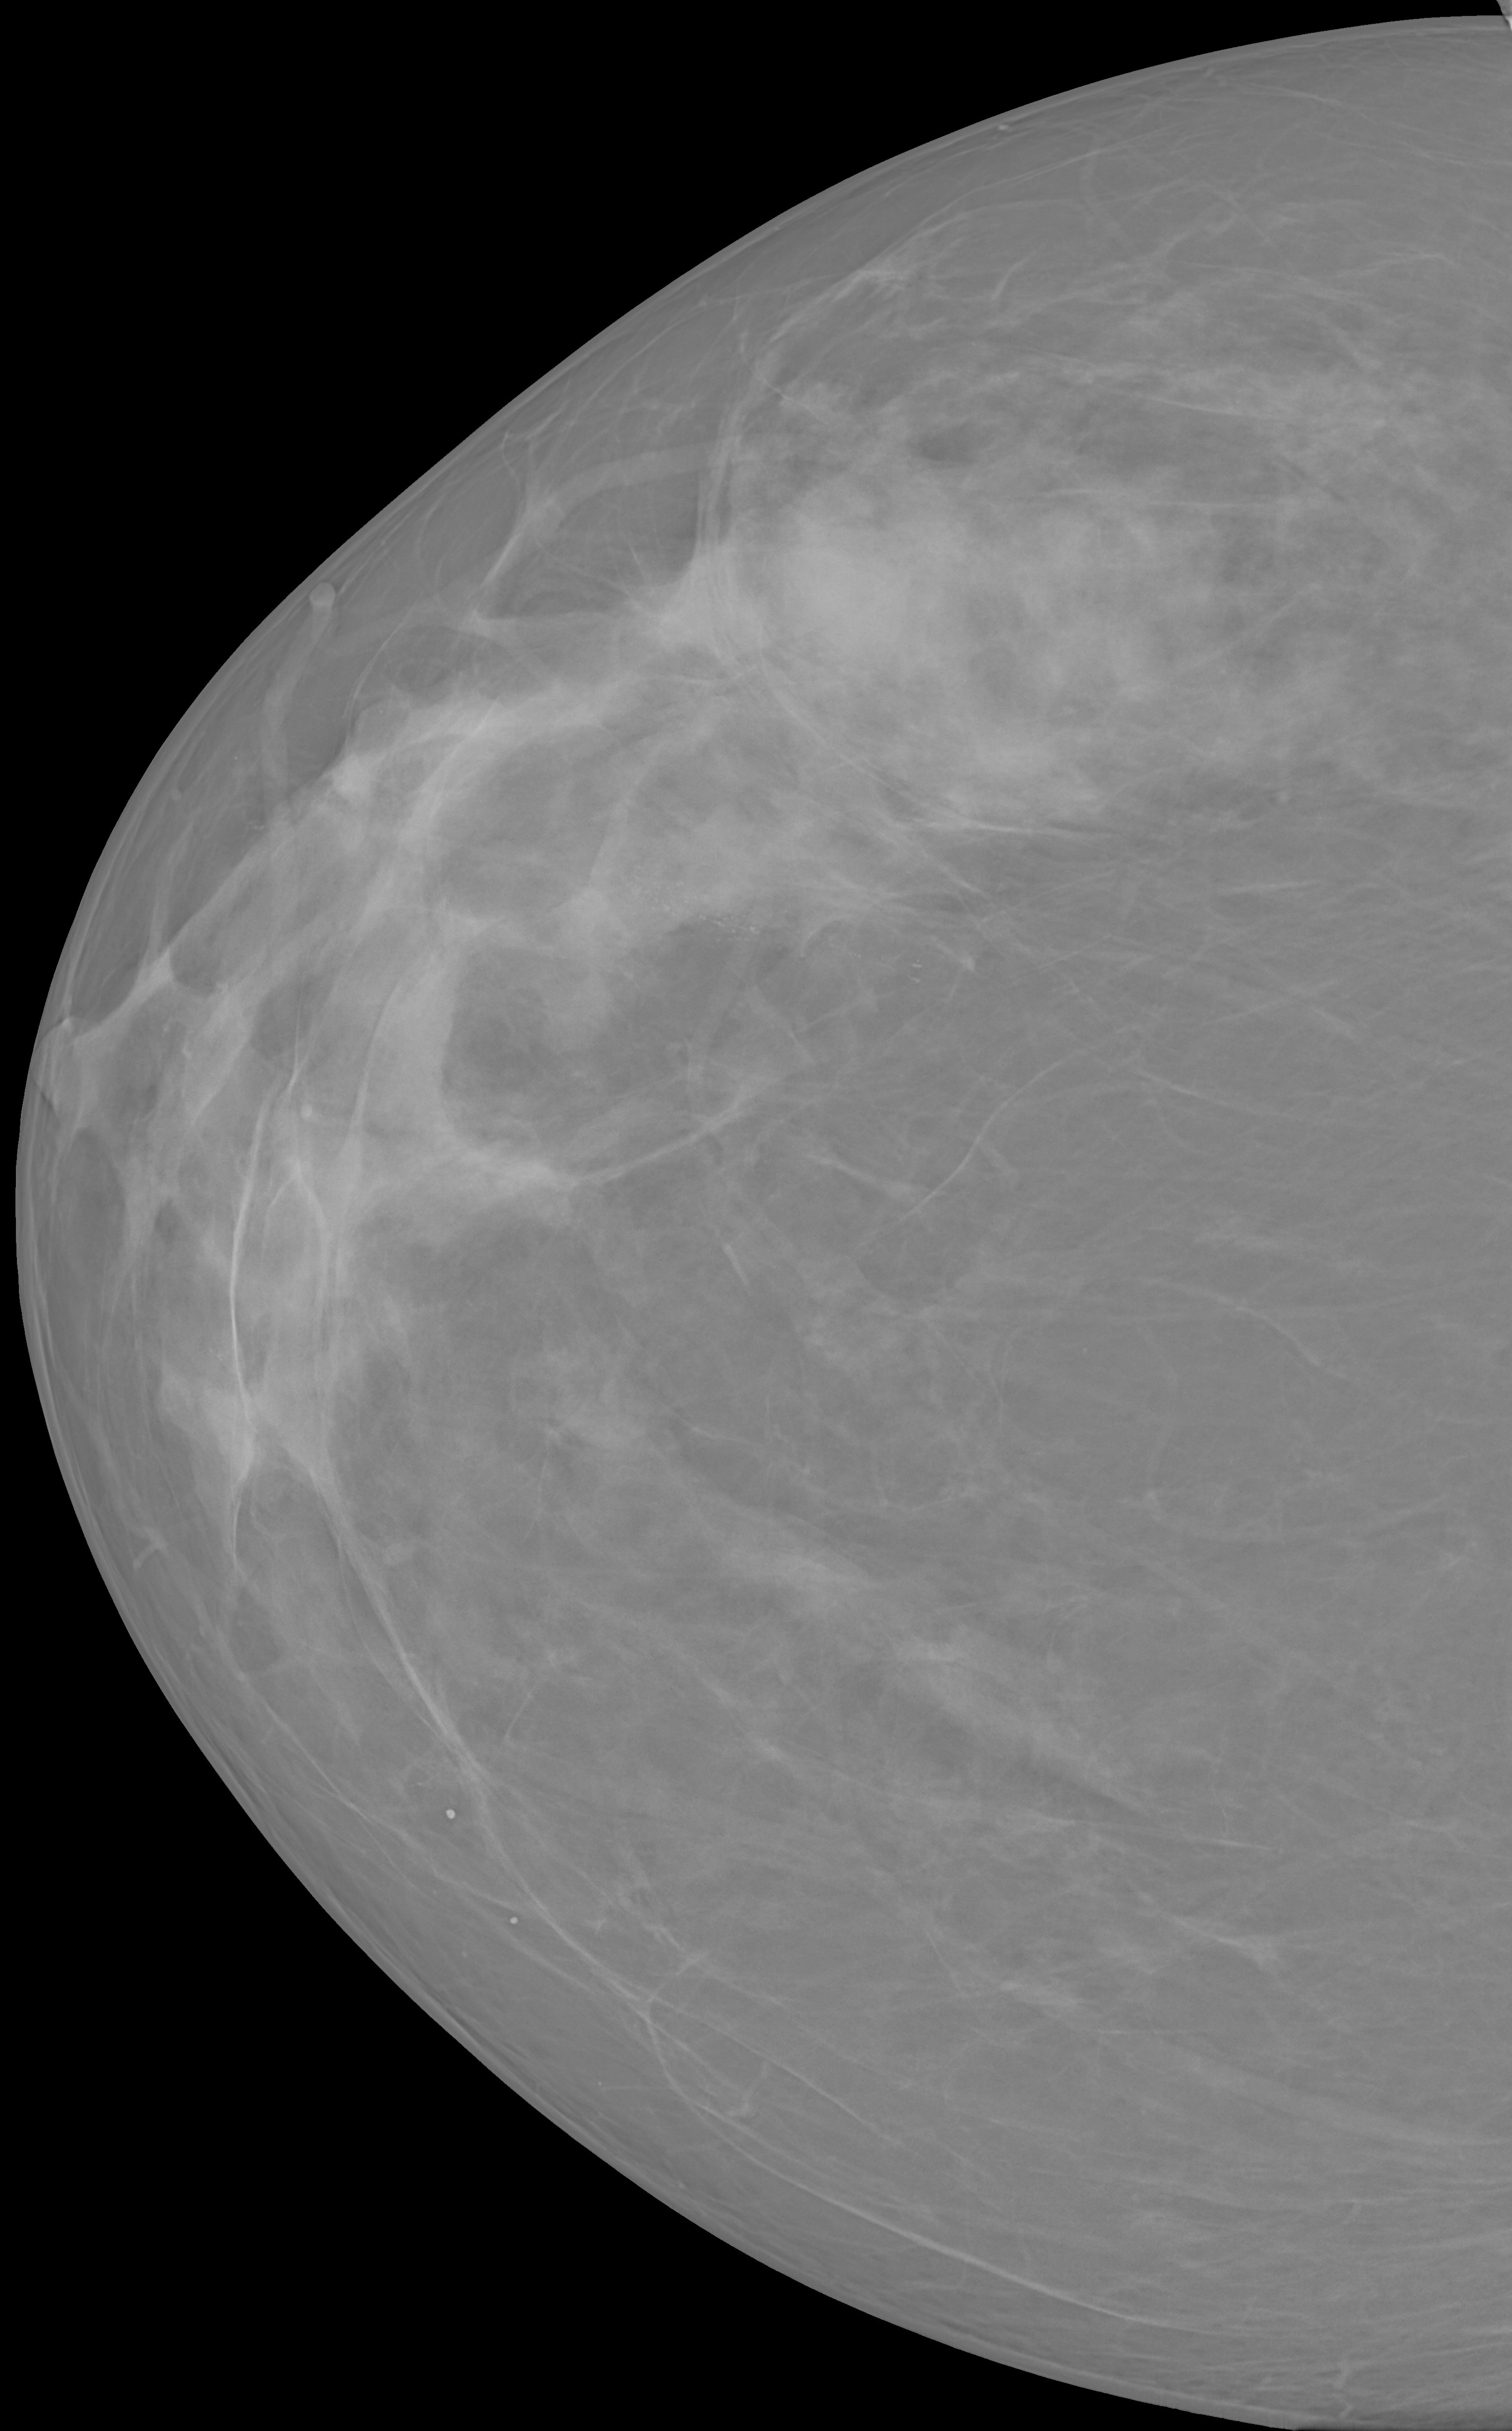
Mammogram of the right breast, CC view.
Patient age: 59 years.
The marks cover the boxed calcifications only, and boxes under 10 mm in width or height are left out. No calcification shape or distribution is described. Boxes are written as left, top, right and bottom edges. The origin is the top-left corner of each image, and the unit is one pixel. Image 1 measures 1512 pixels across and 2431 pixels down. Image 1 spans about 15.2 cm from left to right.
{"image": 1, "finding": "microcalcifications", "boxes": [{"left": 609, "top": 846, "right": 941, "bottom": 997}], "box_sizes": ["33 x 15 mm"]}
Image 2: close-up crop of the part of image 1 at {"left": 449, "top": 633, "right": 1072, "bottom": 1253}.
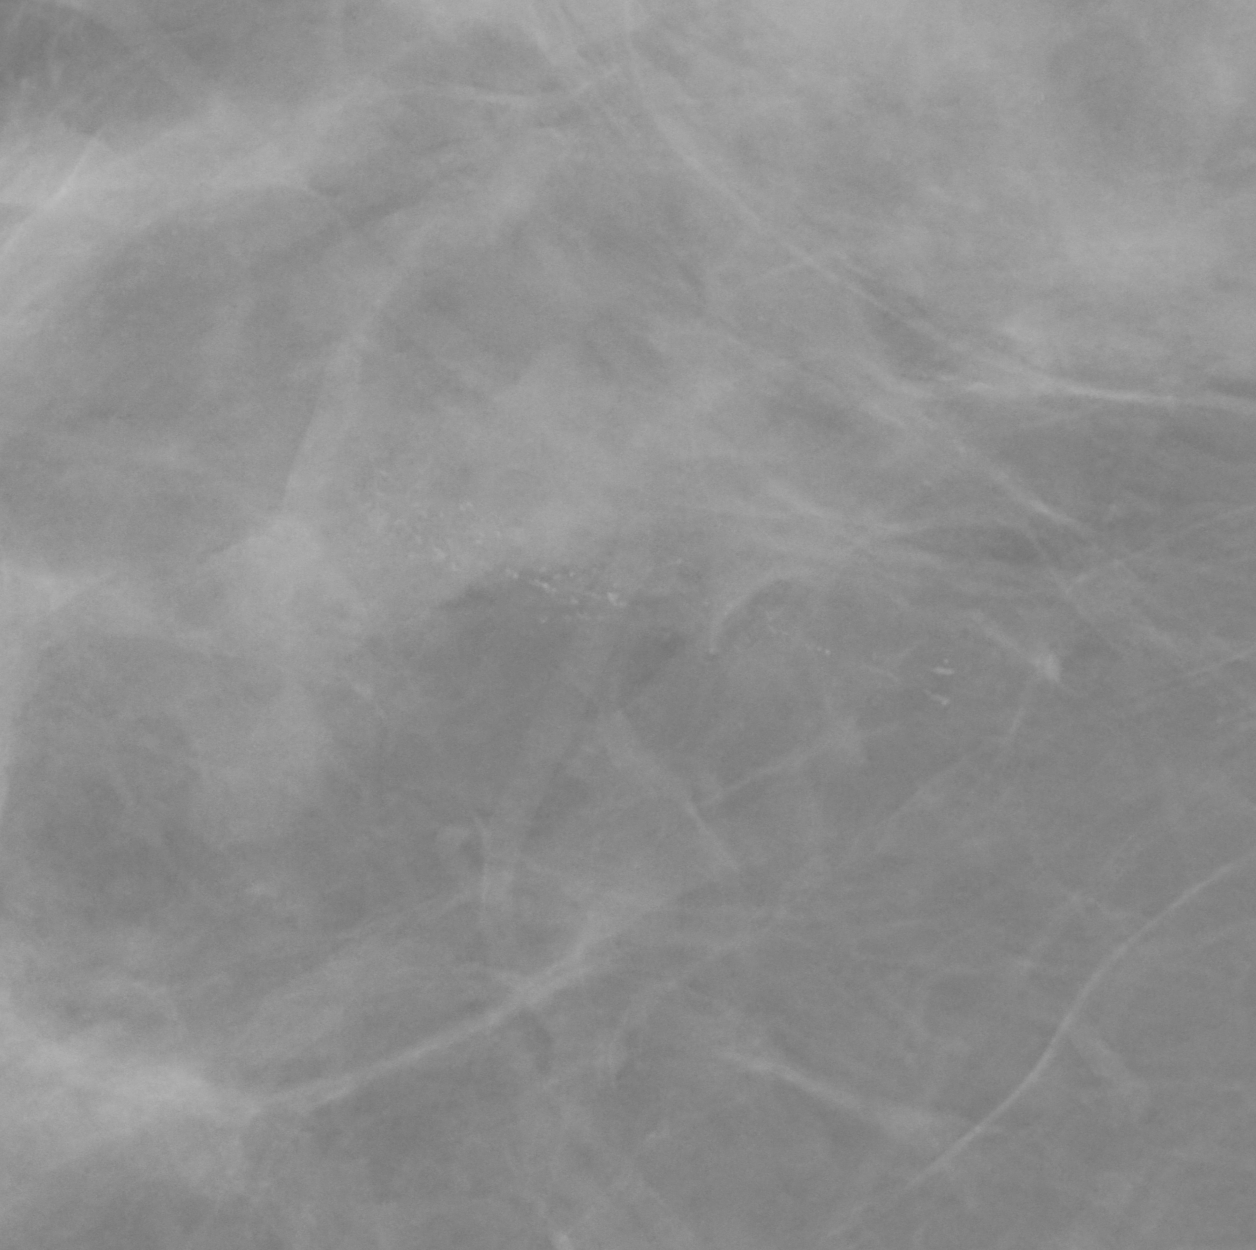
{"image": 2, "finding": "microcalcifications", "boxes": [{"left": 324, "top": 429, "right": 993, "bottom": 734}]}